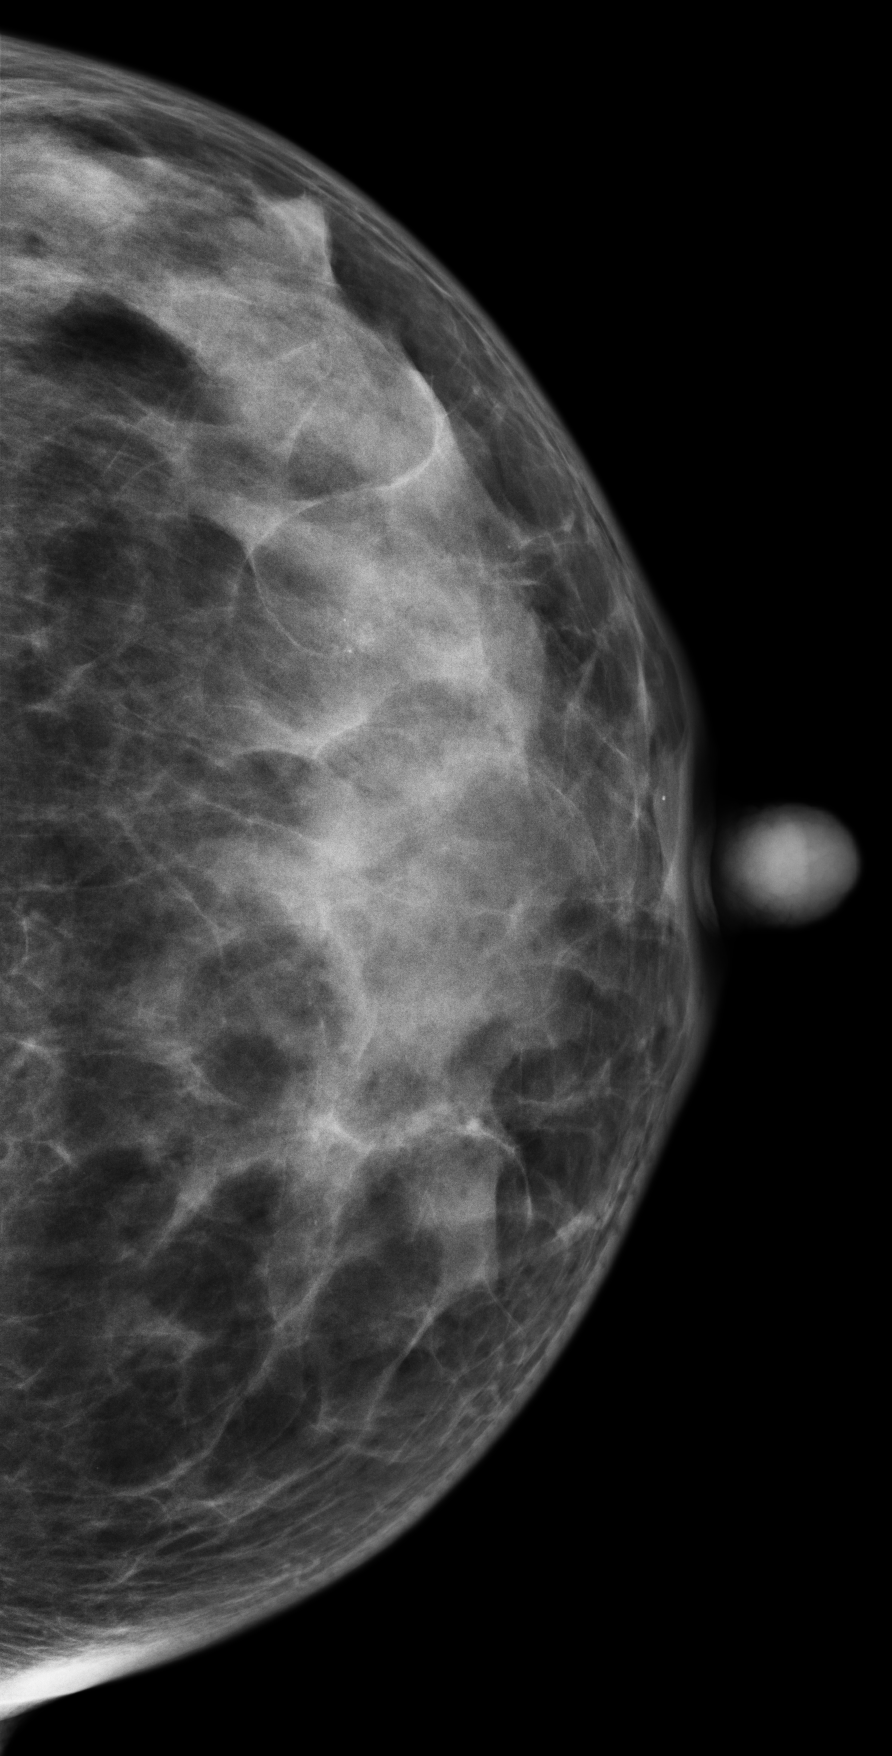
Left craniocaudal mammogram.
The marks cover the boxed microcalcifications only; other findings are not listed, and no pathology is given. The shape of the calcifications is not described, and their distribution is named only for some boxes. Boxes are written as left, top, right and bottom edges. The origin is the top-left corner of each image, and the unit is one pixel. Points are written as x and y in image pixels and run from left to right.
In image 1, one box marks microcalcifications, at {"left": 308, "top": 582, "right": 392, "bottom": 673}.
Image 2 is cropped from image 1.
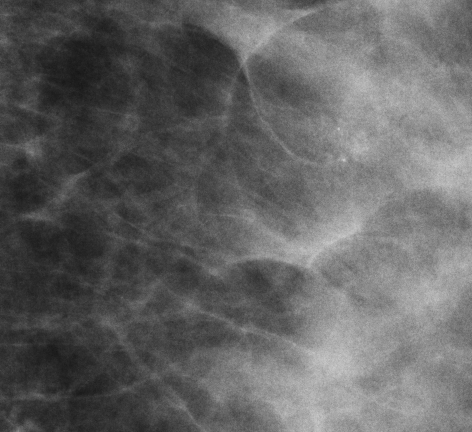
In image 2, the box around the marked calcifications lies at {"left": 302, "top": 91, "right": 386, "bottom": 182}.
The radiologists marked 2 calcifications individually in image 2, at {"x": 338, "y": 129}, {"x": 343, "y": 159}.